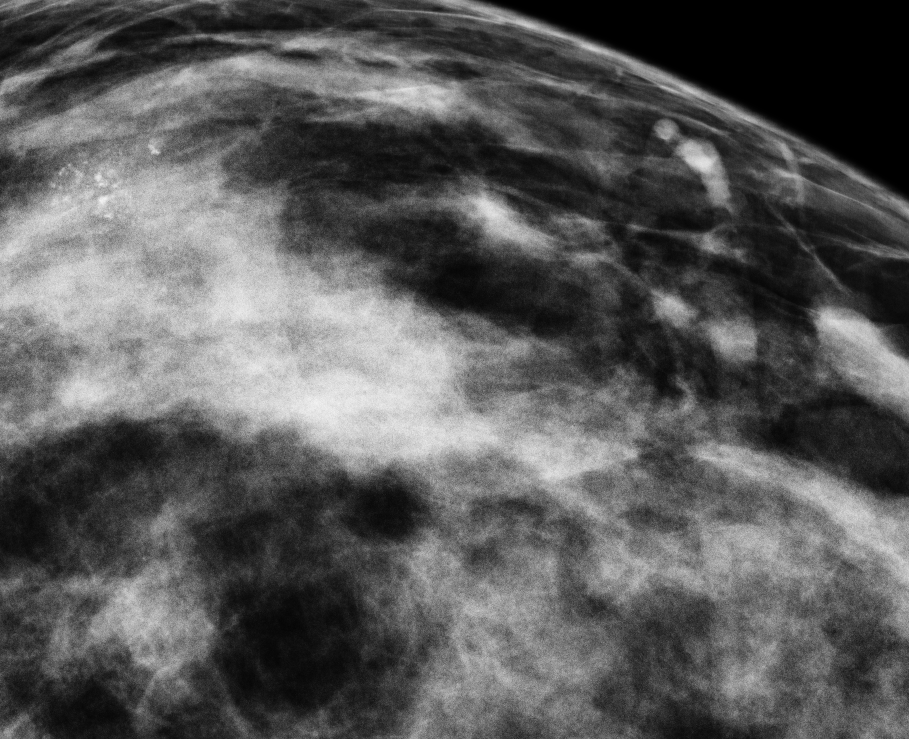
Part of a mammogram, cropped from the full view.
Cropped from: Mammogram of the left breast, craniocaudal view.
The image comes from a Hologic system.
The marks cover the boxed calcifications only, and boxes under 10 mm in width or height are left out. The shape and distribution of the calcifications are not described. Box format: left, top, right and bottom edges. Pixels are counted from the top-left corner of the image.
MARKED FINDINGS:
Marked: calcifications, at (left=33, top=97, right=183, bottom=265).